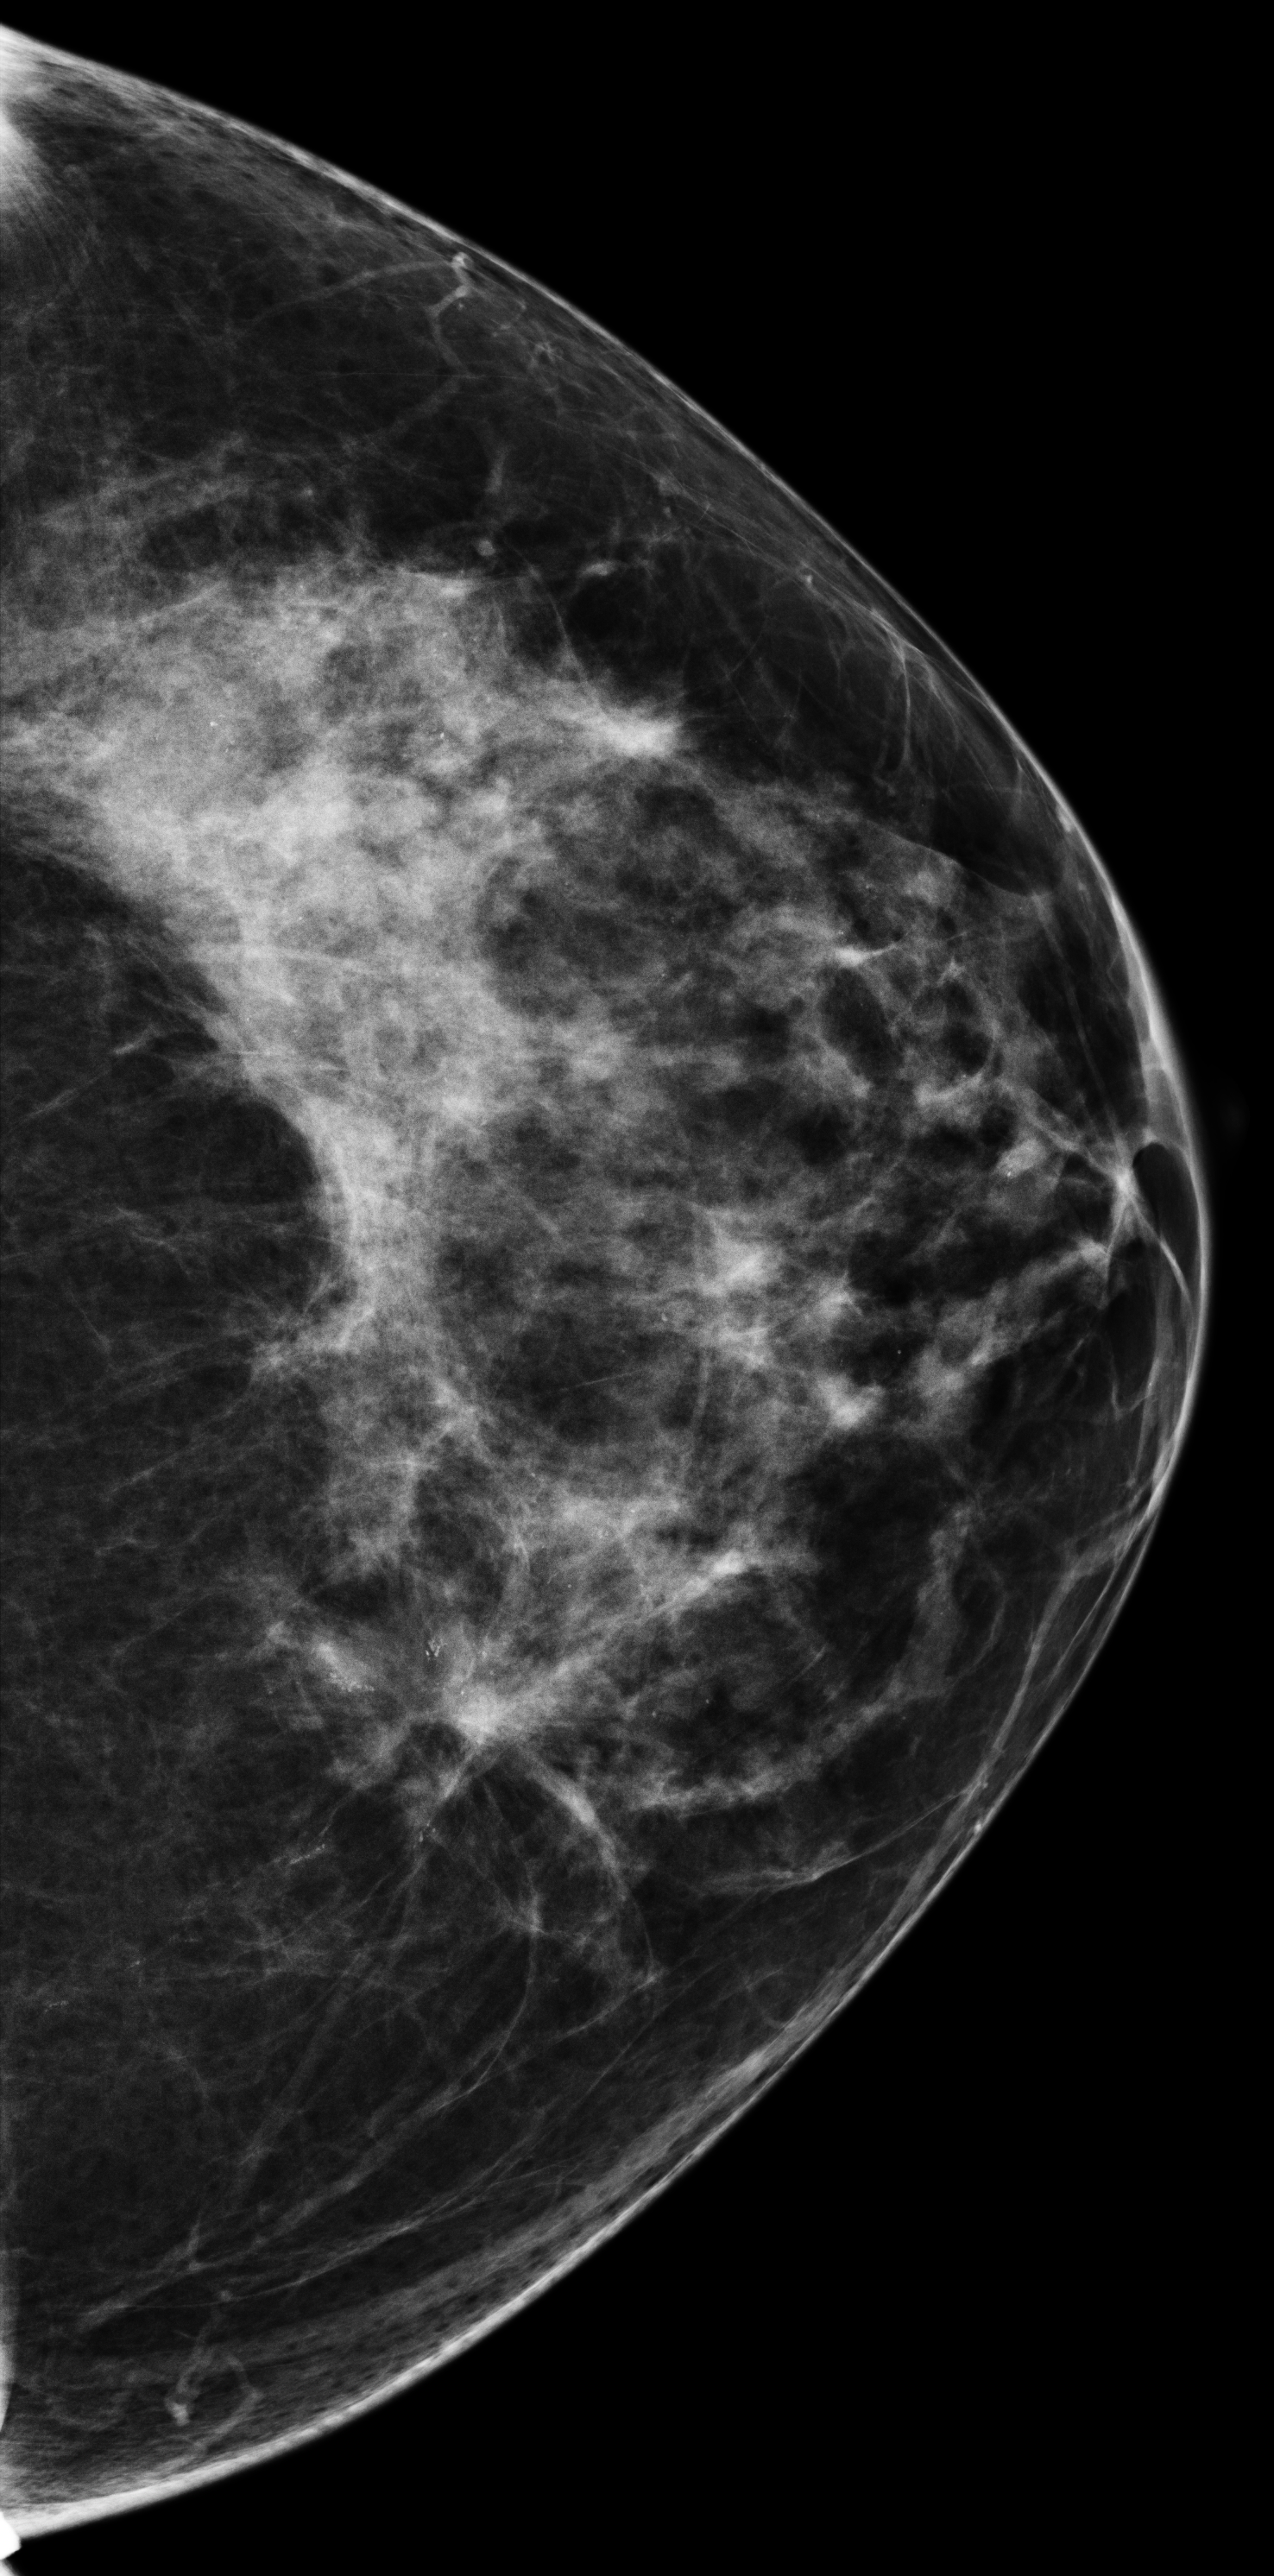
This is the craniocaudal view of the left breast.
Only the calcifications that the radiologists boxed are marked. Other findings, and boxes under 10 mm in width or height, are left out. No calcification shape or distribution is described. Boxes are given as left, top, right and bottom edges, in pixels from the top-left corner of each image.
Marked in image 1: microcalcifications, at {"left": 288, "top": 1531, "right": 759, "bottom": 1852}.
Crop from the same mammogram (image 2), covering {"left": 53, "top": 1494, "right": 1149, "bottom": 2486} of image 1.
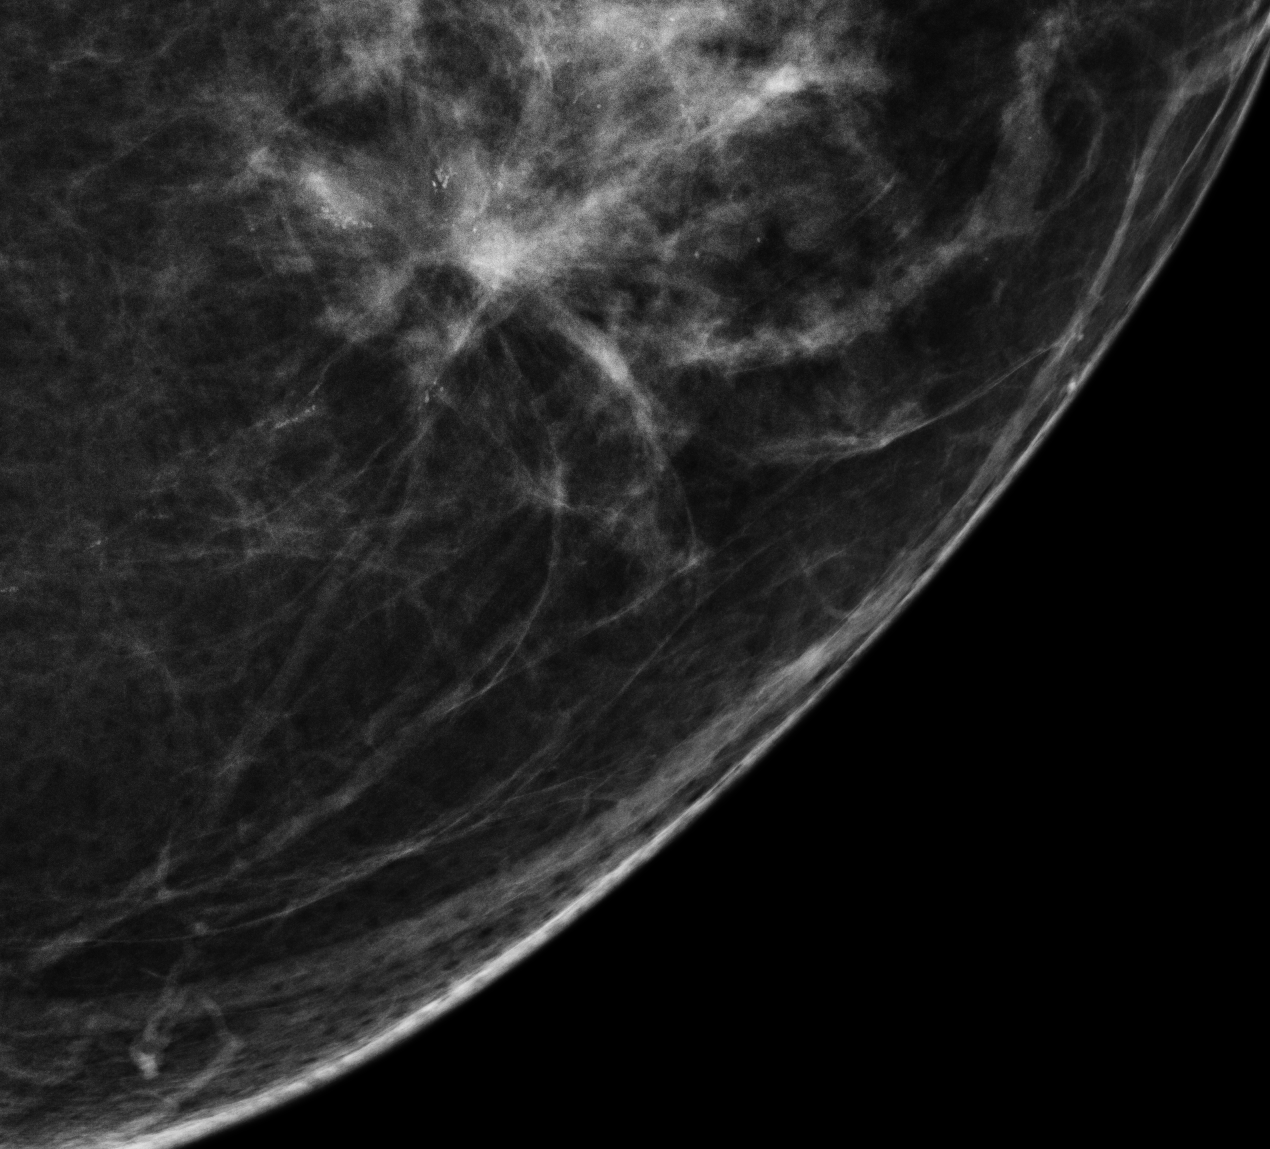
Marked in image 2: microcalcifications, at {"left": 273, "top": 42, "right": 818, "bottom": 414}.